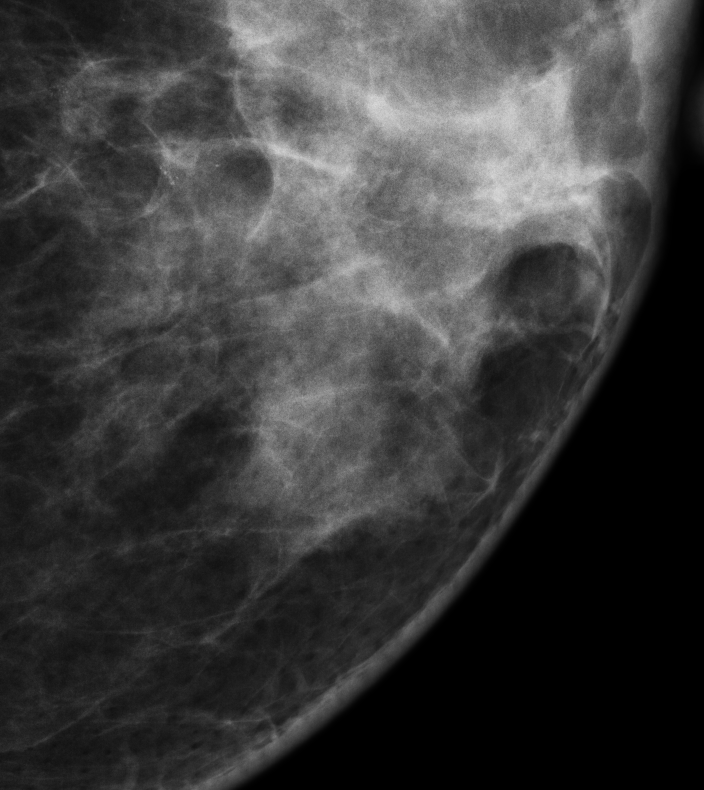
This image is cropped from a mammogram.
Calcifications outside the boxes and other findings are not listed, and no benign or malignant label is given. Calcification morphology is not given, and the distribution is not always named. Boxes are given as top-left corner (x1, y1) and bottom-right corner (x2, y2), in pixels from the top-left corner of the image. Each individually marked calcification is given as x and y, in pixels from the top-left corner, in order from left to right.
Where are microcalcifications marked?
The radiologists marked microcalcifications: (x1=22, y1=68, x2=222, y2=192).
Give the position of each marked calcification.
10 individual microcalcifications are marked: (x=51, y=94), (x=54, y=86), (x=57, y=85), (x=62, y=86), (x=67, y=92), (x=161, y=168), (x=165, y=172), (x=172, y=183), (x=177, y=177), (x=216, y=165).